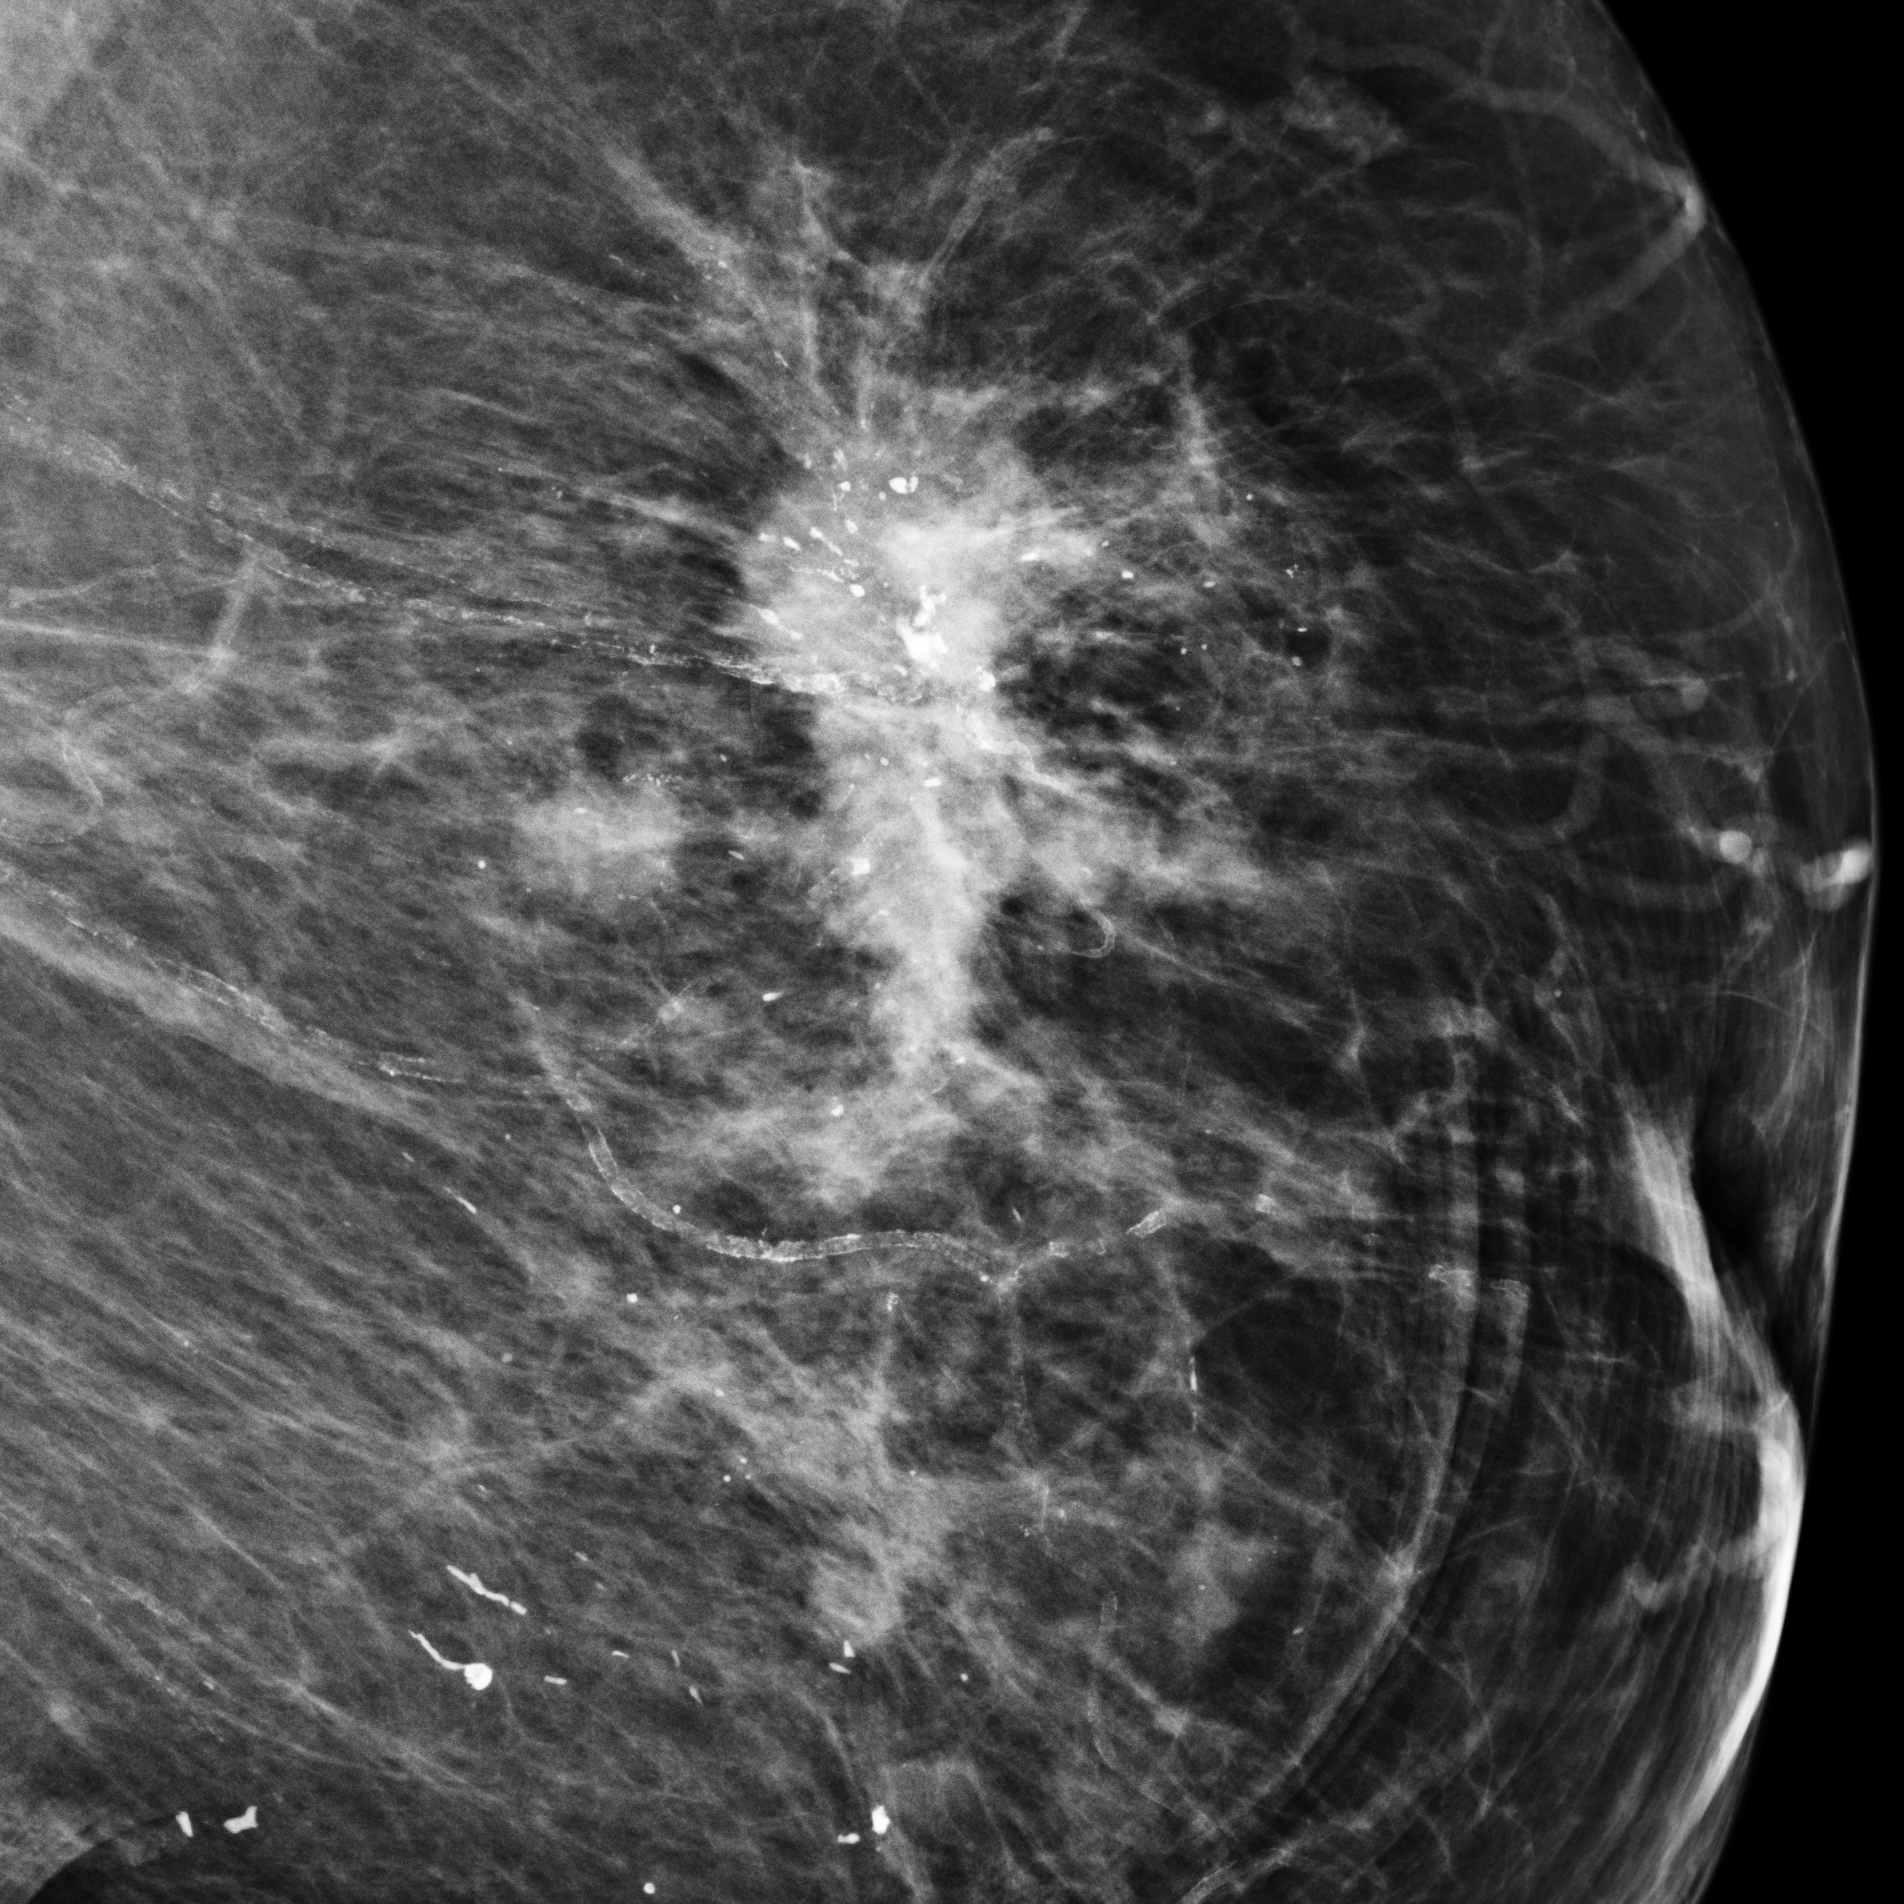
Cropped detail of a digital mammogram.
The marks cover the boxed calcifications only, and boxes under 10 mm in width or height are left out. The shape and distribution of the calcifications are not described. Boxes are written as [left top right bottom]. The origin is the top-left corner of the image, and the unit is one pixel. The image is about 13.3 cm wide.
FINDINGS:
In the image, two boxes mark microcalcifications, at [490 751 707 941] and [696 281 1301 1101].
Size of the boxes: about 15 x 13 mm and 42 x 57 mm (width x height).